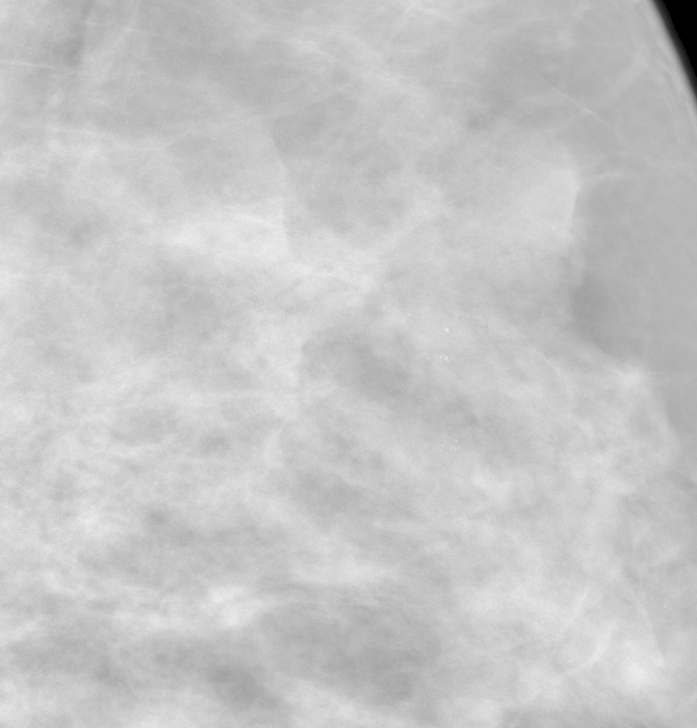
Part of a mammogram, cropped from the full view.
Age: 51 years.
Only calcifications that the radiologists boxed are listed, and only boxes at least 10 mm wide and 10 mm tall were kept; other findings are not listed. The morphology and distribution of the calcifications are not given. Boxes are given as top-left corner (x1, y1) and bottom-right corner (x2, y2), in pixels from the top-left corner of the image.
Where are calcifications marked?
In the image, one box marks calcifications, at (x1=345, y1=257, x2=525, y2=406).